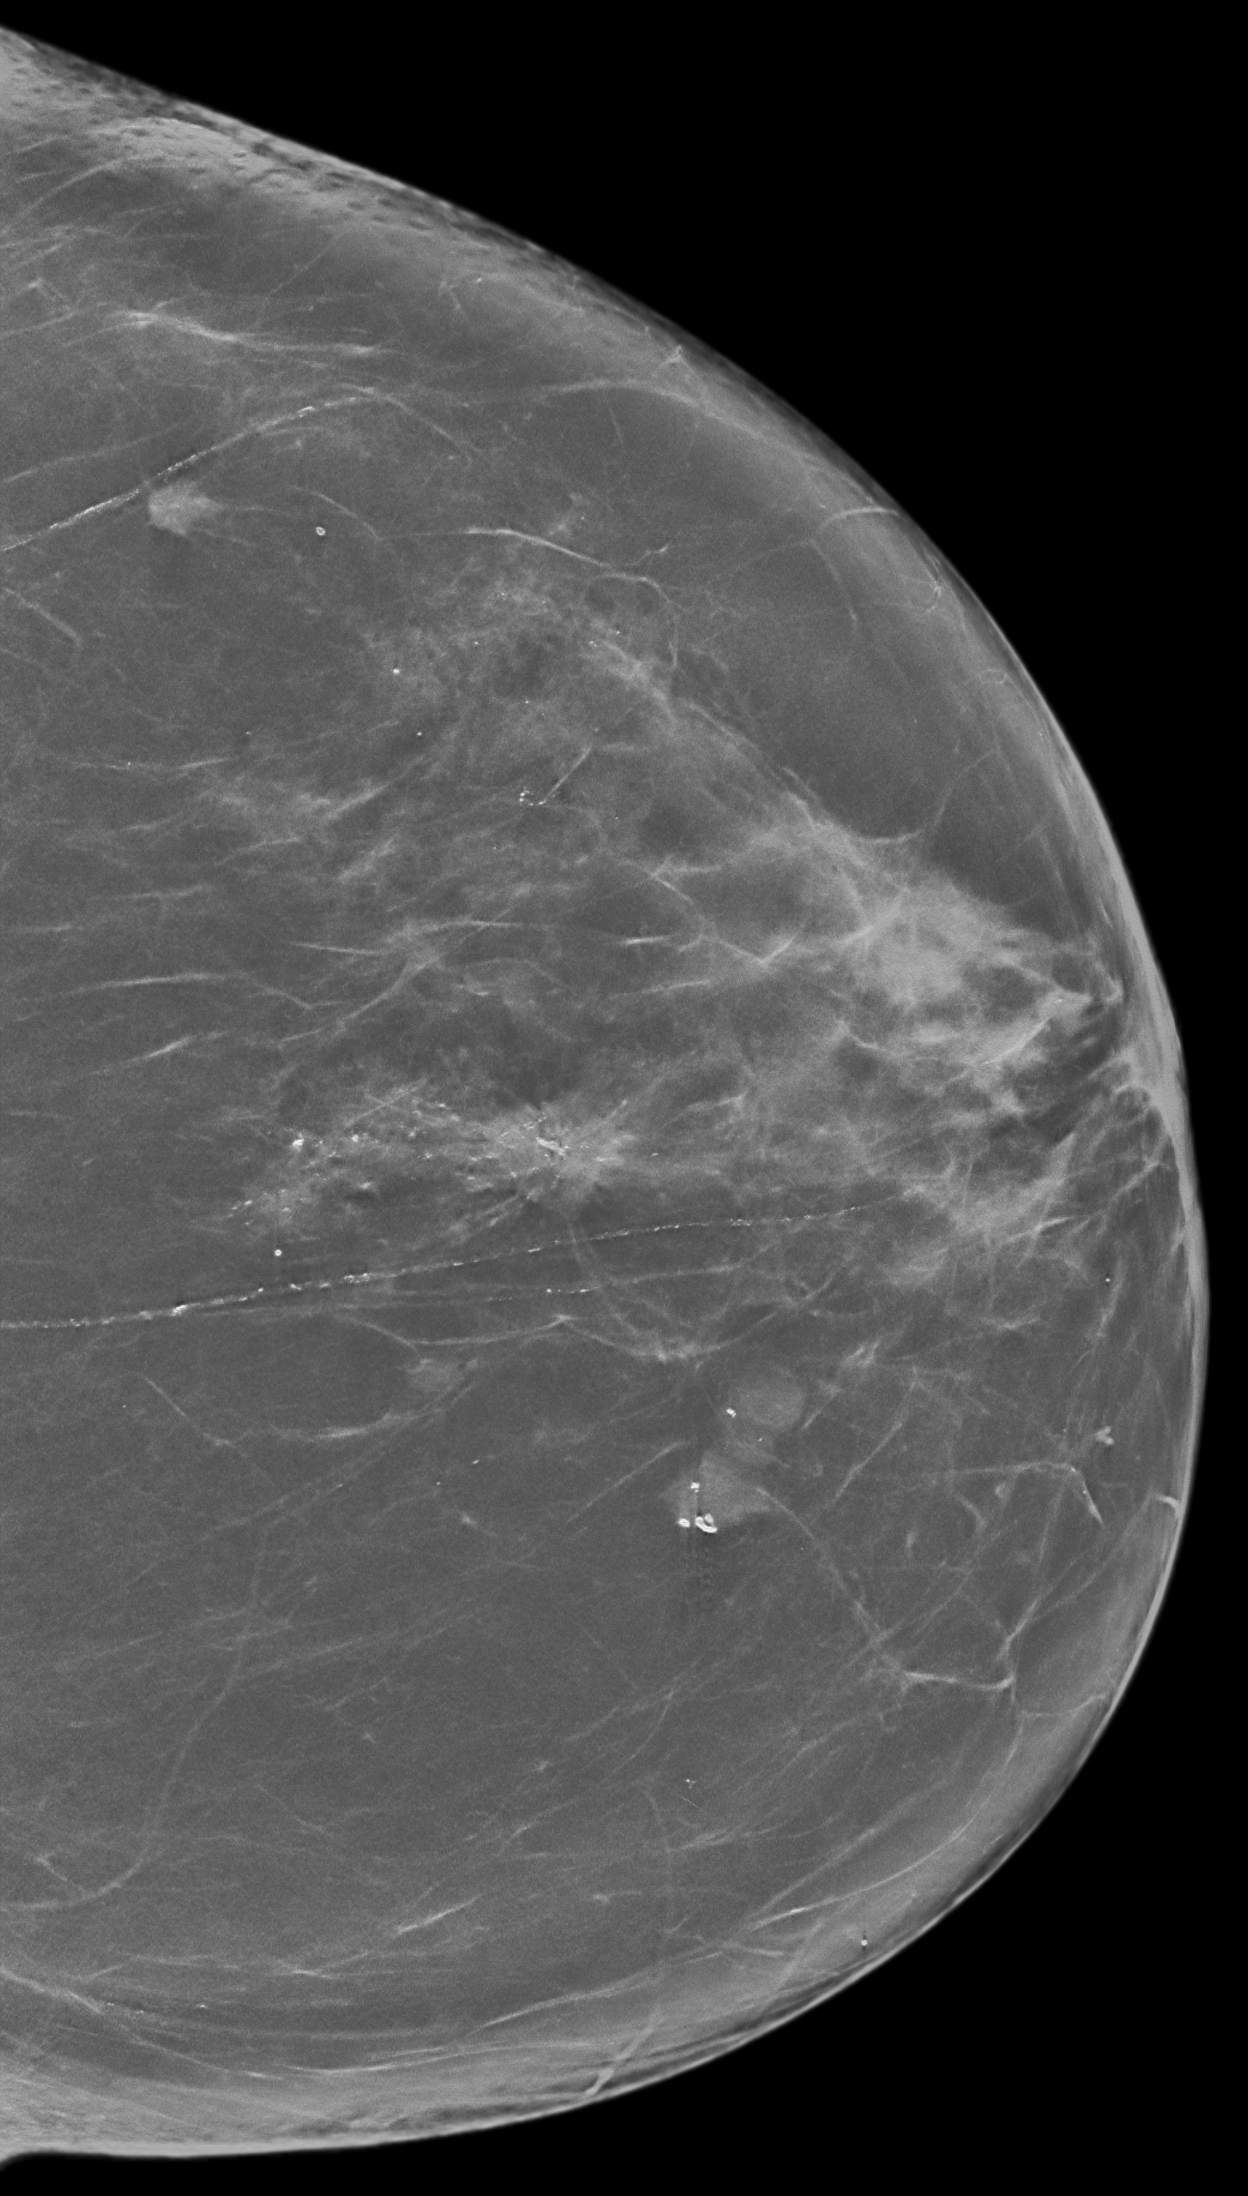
This is the craniocaudal (CC) view of the left breast.
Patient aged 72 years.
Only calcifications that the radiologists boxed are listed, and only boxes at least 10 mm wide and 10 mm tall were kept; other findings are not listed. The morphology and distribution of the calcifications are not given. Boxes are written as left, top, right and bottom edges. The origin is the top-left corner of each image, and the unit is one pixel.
Marked in image 1: calcifications, at {"left": 475, "top": 1087, "right": 636, "bottom": 1214}.
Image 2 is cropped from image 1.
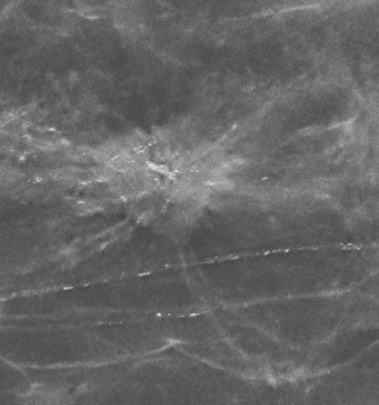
Marked in image 2: calcifications, at {"left": 85, "top": 111, "right": 246, "bottom": 238}.